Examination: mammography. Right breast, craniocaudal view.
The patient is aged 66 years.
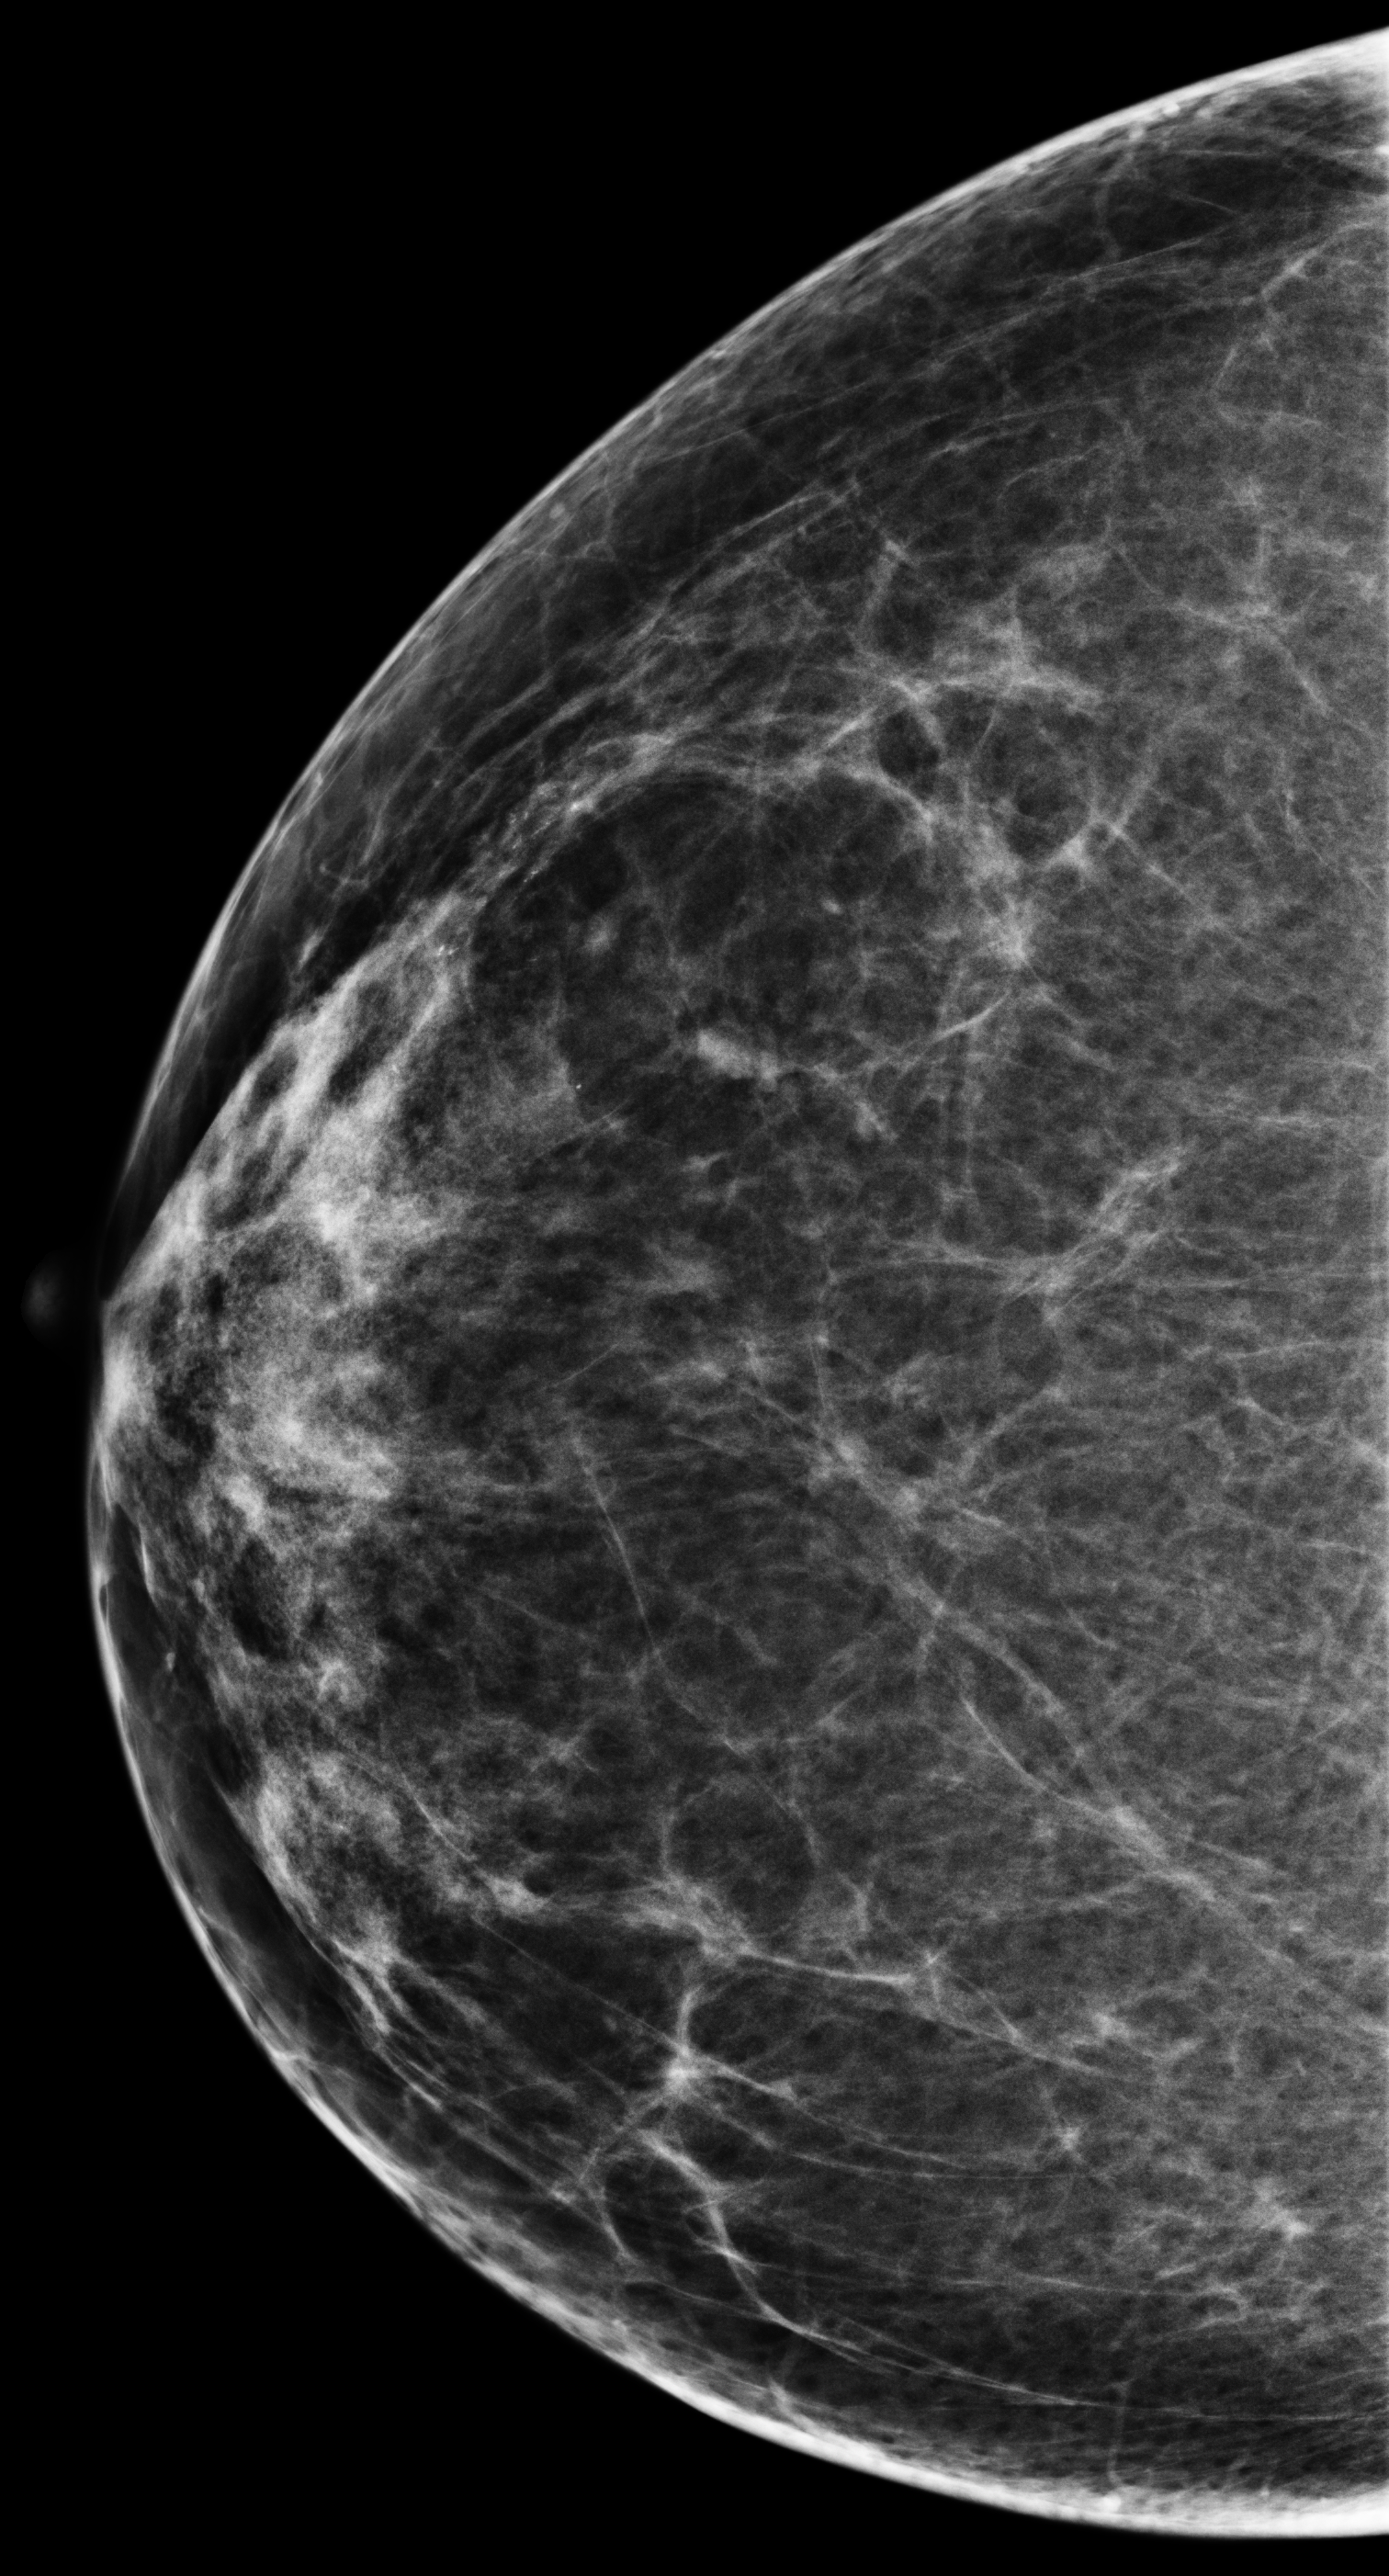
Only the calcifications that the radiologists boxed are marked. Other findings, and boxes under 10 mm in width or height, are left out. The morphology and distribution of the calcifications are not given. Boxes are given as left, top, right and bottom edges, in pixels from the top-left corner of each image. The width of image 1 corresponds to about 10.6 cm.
{"image": 1, "finding": "microcalcifications", "boxes": [{"left": 392, "top": 766, "right": 608, "bottom": 1015}], "box_sizes": ["16 x 19 mm"]}
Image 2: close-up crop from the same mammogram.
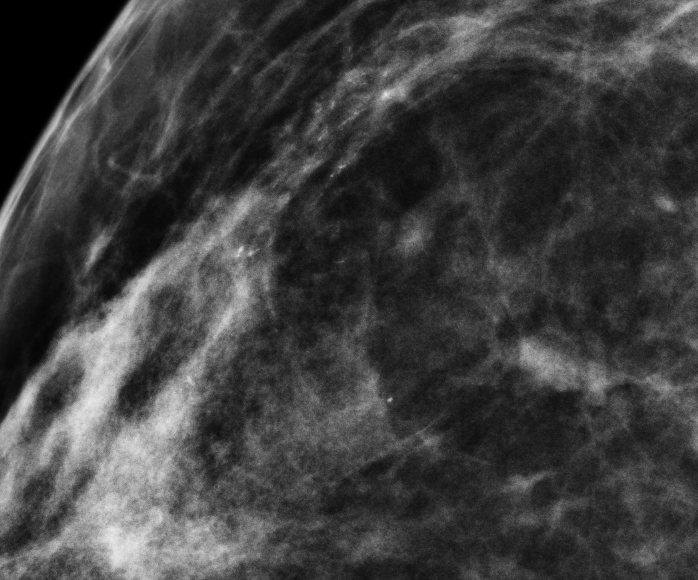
{"image": 2, "finding": "microcalcifications", "boxes": [{"left": 187, "top": 51, "right": 422, "bottom": 322}]}